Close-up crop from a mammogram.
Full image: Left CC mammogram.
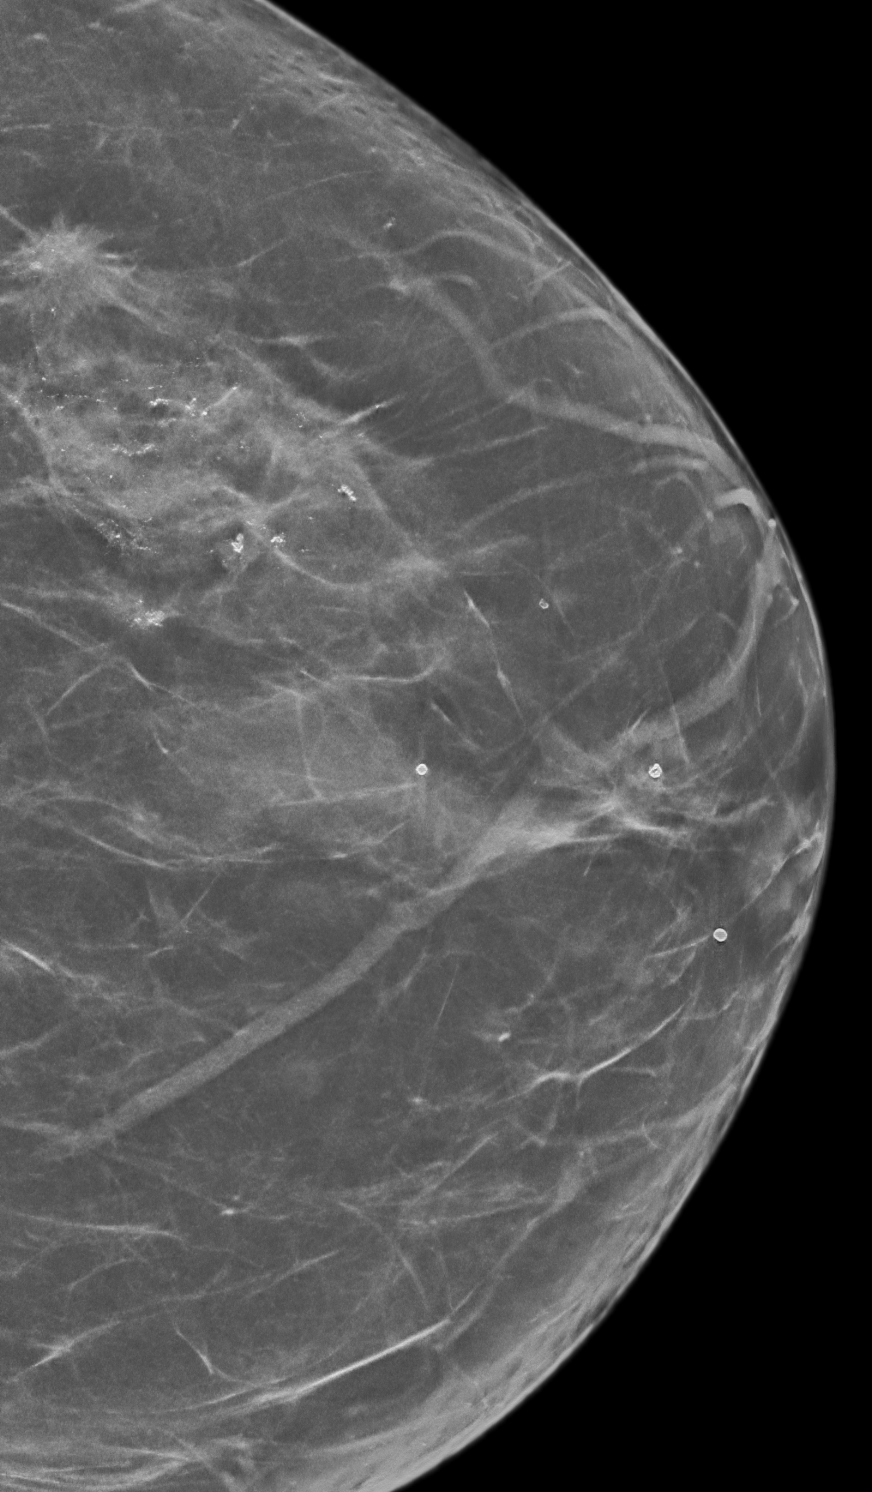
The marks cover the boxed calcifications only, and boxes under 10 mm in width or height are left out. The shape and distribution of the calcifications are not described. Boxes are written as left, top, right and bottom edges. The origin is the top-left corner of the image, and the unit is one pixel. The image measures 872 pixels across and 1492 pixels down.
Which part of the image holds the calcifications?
The radiologists marked calcifications: (left=10, top=337, right=411, bottom=632).